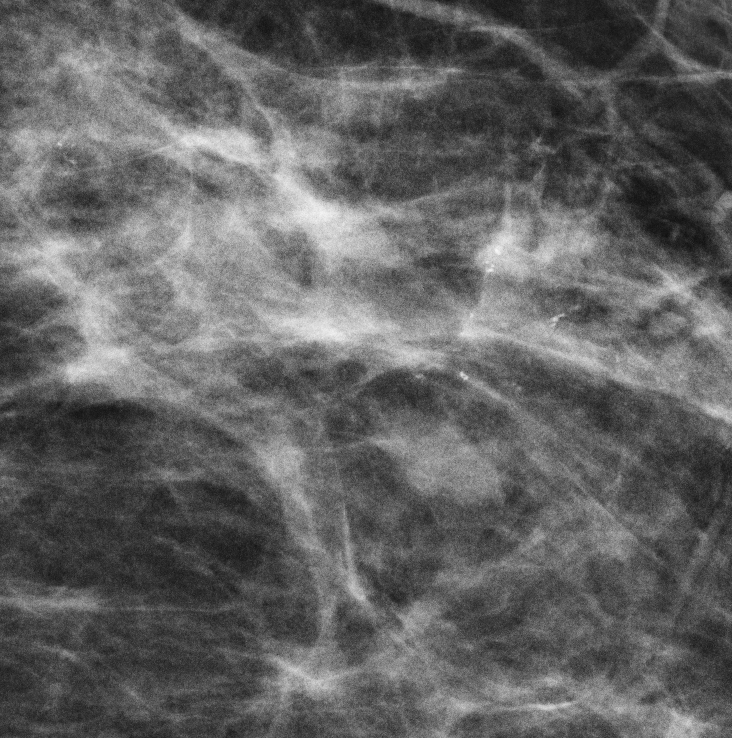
Close-up crop from a mammogram.
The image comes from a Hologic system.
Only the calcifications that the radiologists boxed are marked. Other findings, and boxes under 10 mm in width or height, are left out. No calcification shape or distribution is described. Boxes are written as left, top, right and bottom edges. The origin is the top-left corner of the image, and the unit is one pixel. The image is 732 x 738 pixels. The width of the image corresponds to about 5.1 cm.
Microcalcifications are marked (one box): {"left": 431, "top": 250, "right": 635, "bottom": 400}.
Size of the box: about 14 x 11 mm (width x height).